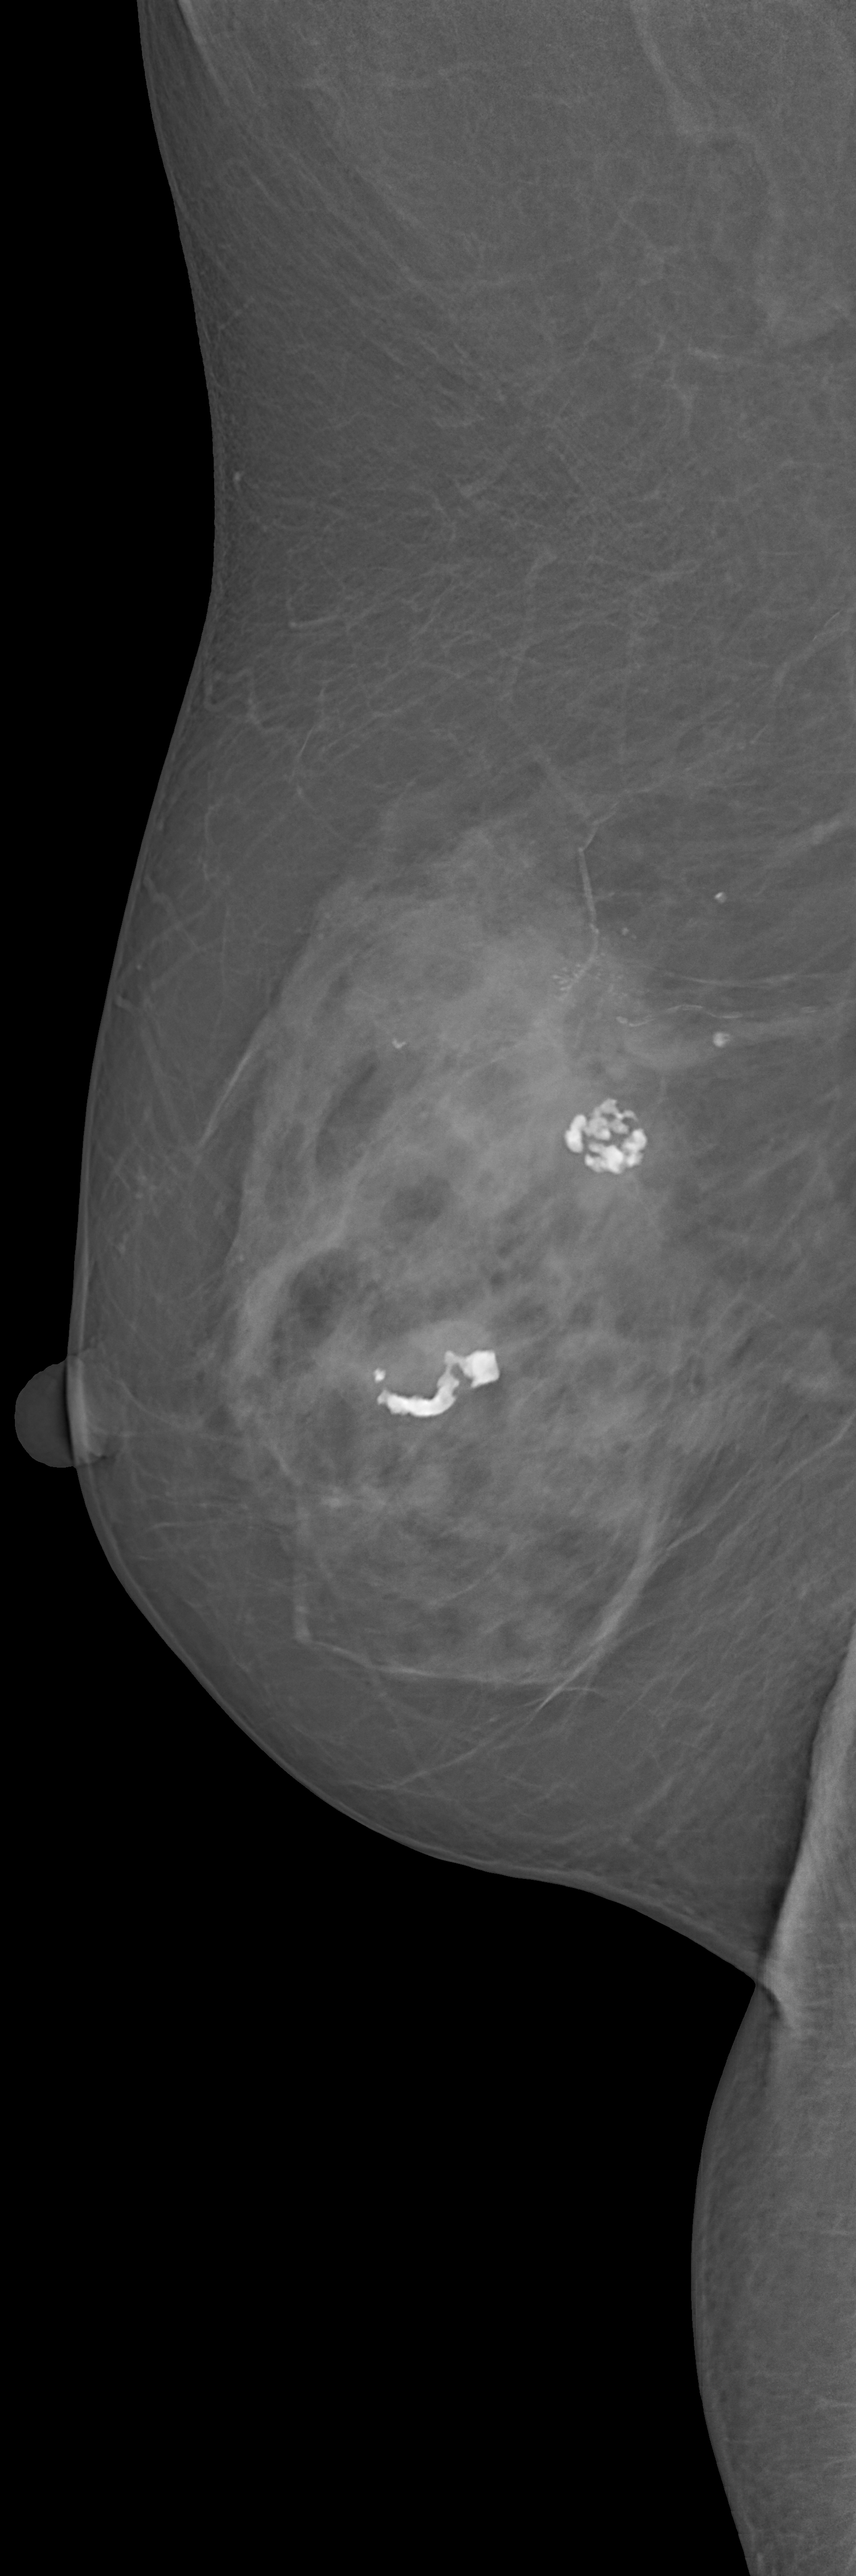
Right mediolateral oblique mammogram.
Mammography unit: Philips.
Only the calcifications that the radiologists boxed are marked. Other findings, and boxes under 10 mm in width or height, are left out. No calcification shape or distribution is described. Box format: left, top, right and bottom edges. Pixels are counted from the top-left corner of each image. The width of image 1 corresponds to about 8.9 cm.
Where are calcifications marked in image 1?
Calcifications are marked in image 1 (one box): (left=541, top=917, right=653, bottom=1044).
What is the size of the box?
The box measures about 12 x 13 mm (width x height).
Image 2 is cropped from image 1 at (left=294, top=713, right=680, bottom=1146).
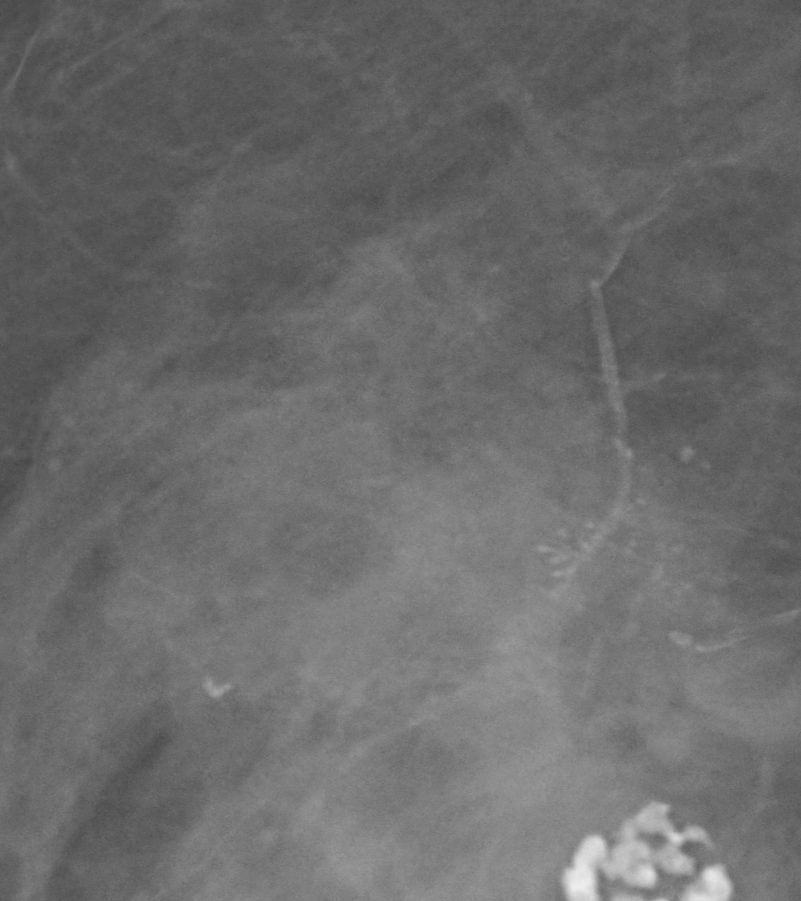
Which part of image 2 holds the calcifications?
In image 2, the box around the marked calcifications lies at (left=512, top=424, right=745, bottom=688).